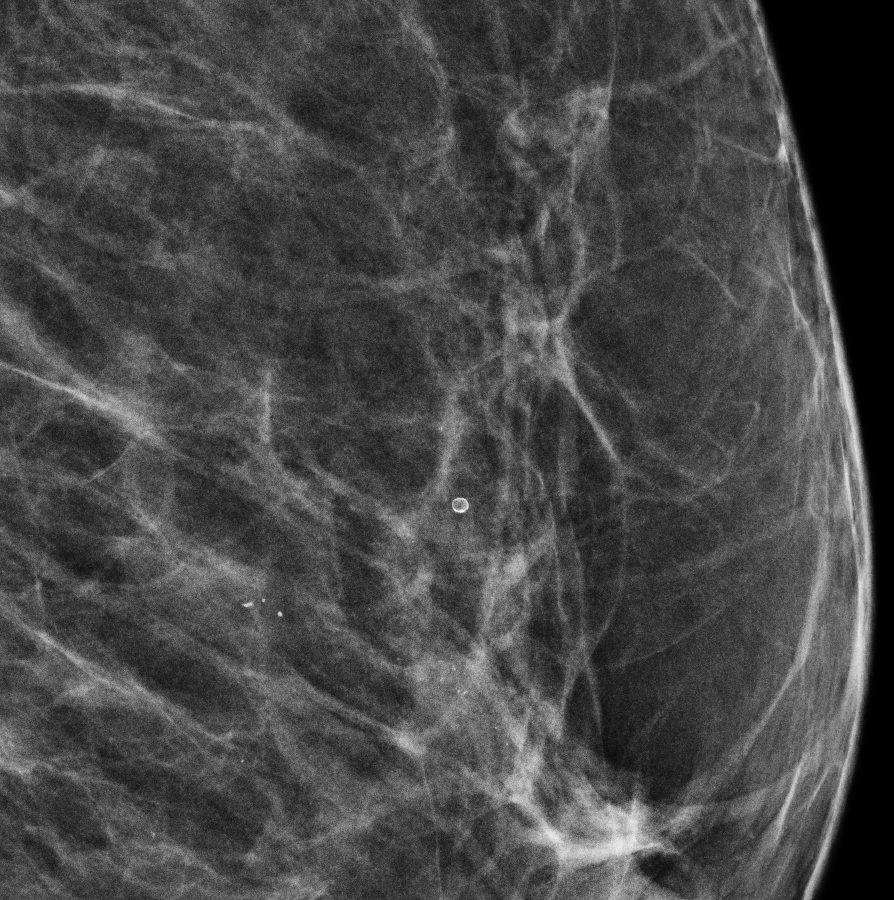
Part of a mammogram, cropped from the full view.
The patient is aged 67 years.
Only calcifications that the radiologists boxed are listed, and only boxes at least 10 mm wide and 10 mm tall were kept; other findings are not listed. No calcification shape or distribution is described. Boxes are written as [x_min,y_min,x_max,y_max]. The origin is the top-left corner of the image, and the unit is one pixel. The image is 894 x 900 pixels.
The radiologists marked microcalcifications: [393,618,546,783].